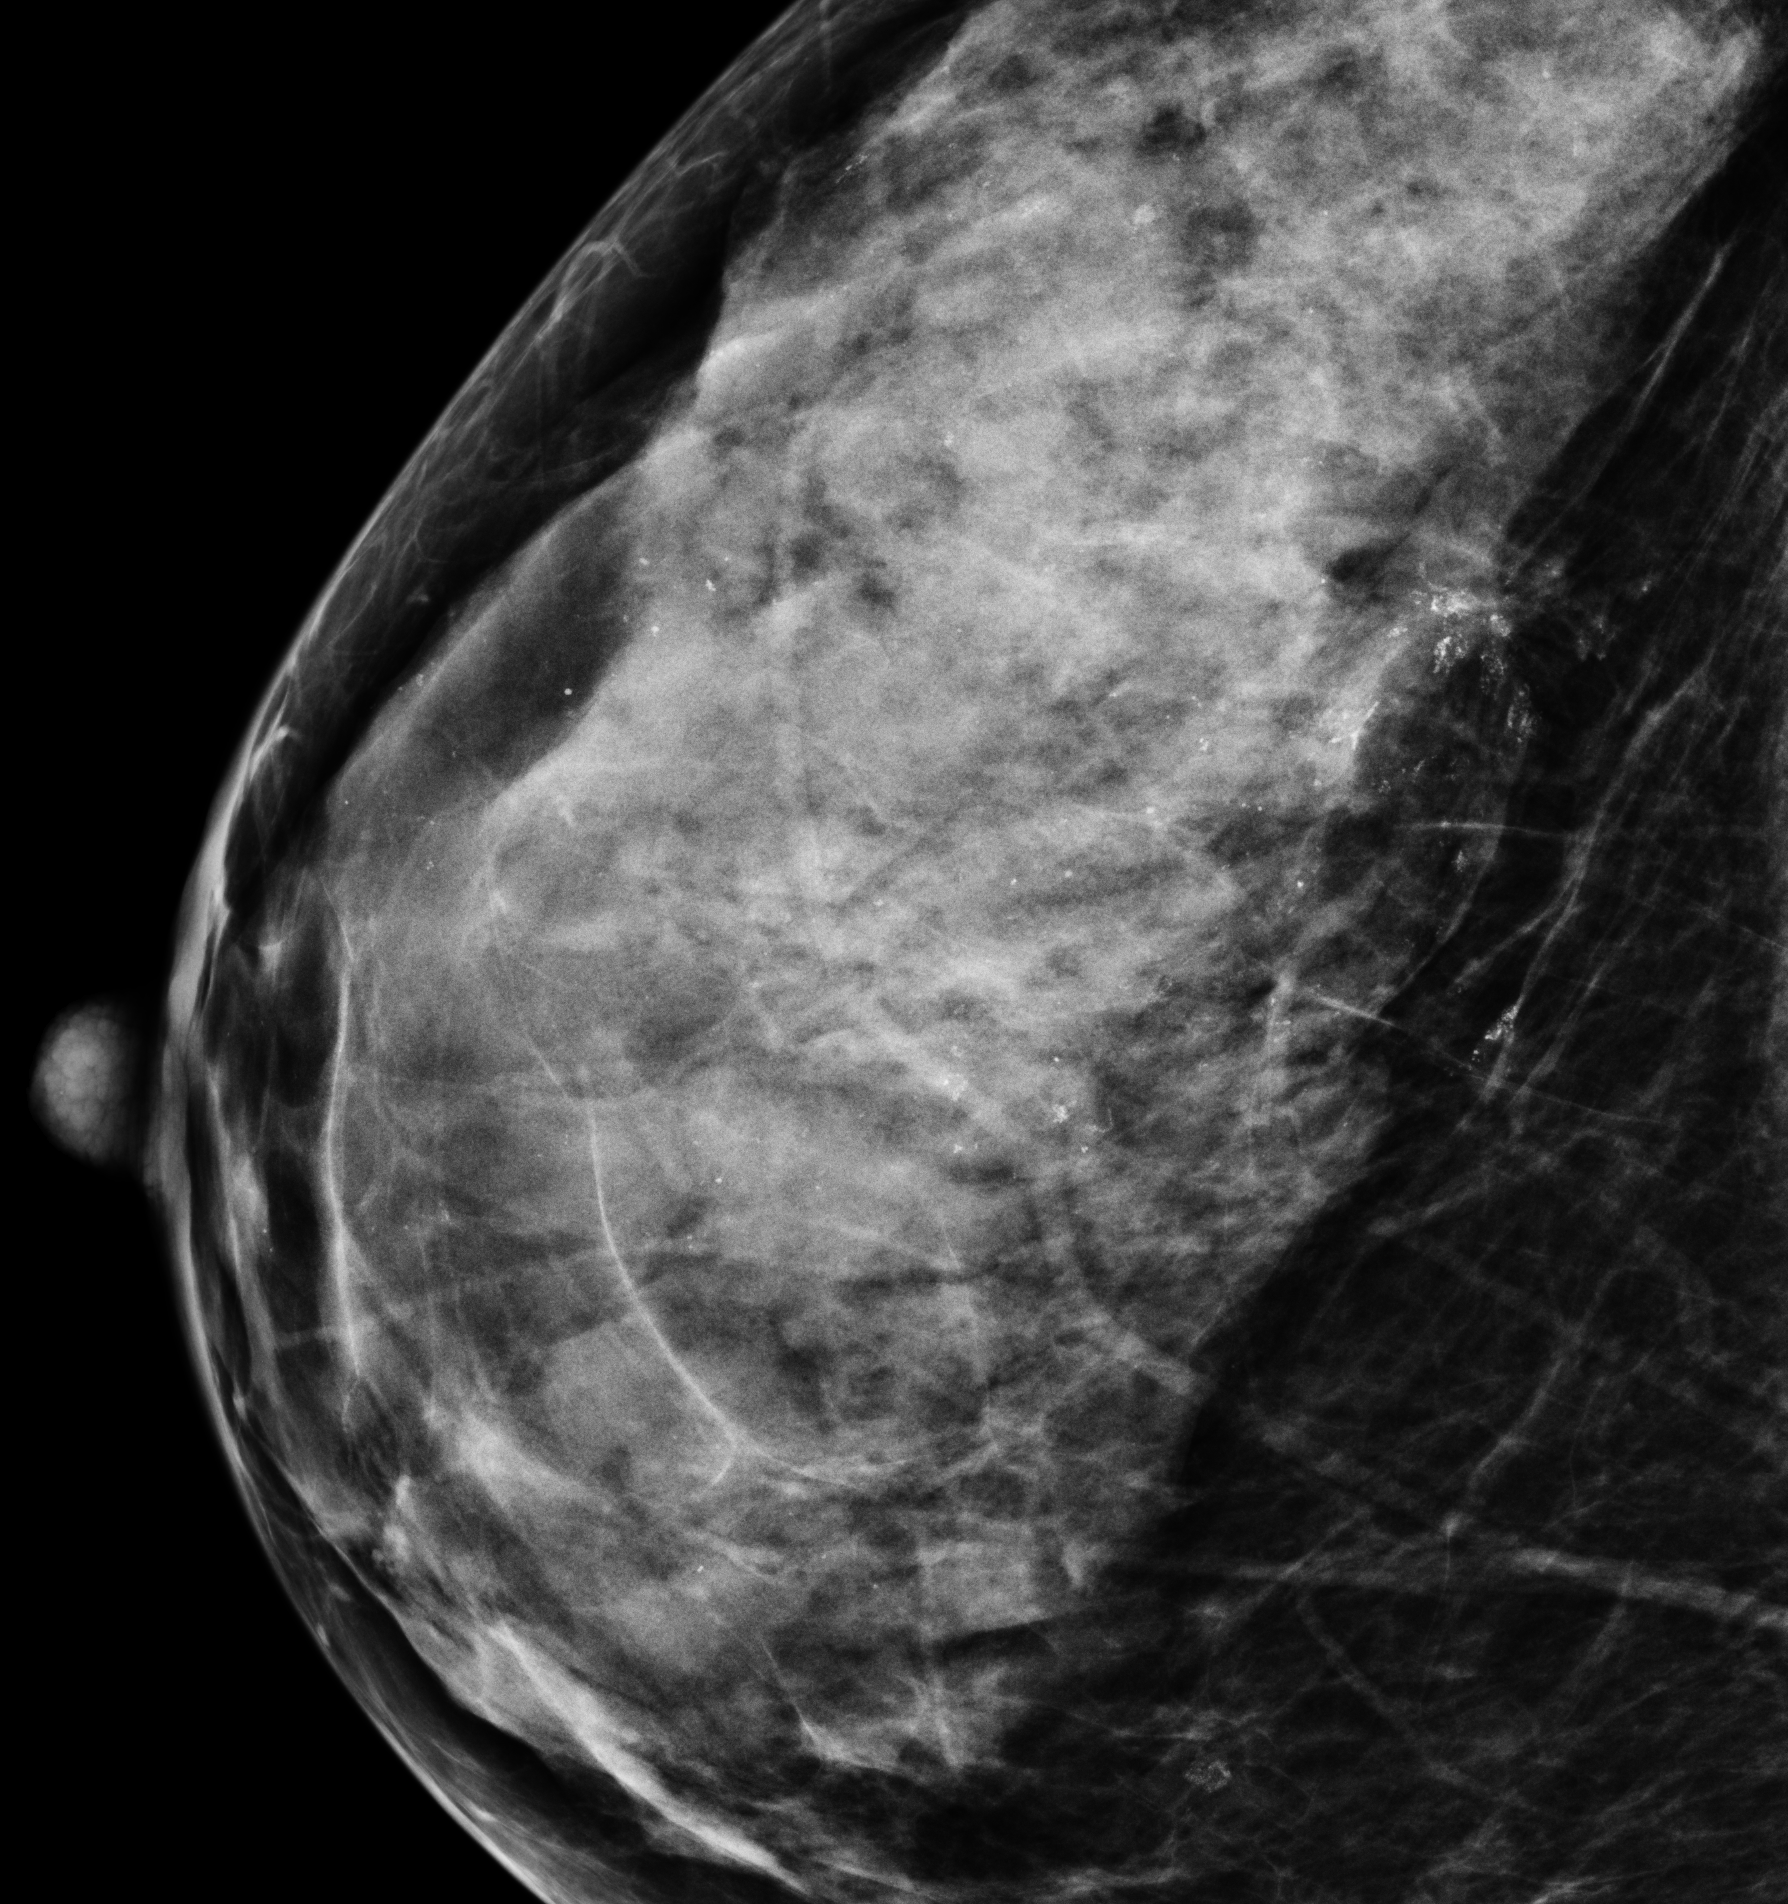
This image is cropped from a mammogram.
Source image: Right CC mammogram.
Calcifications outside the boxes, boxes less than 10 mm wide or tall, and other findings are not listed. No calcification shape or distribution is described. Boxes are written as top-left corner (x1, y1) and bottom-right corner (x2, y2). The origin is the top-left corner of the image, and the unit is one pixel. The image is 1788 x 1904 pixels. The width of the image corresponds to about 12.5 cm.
{"finding": "calcifications", "boxes": [{"x1": 891, "y1": 717, "x2": 1446, "y2": 1161}, {"x1": 1400, "y1": 520, "x2": 1604, "y2": 691}], "box_sizes": ["39 x 31 mm", "14 x 12 mm"]}